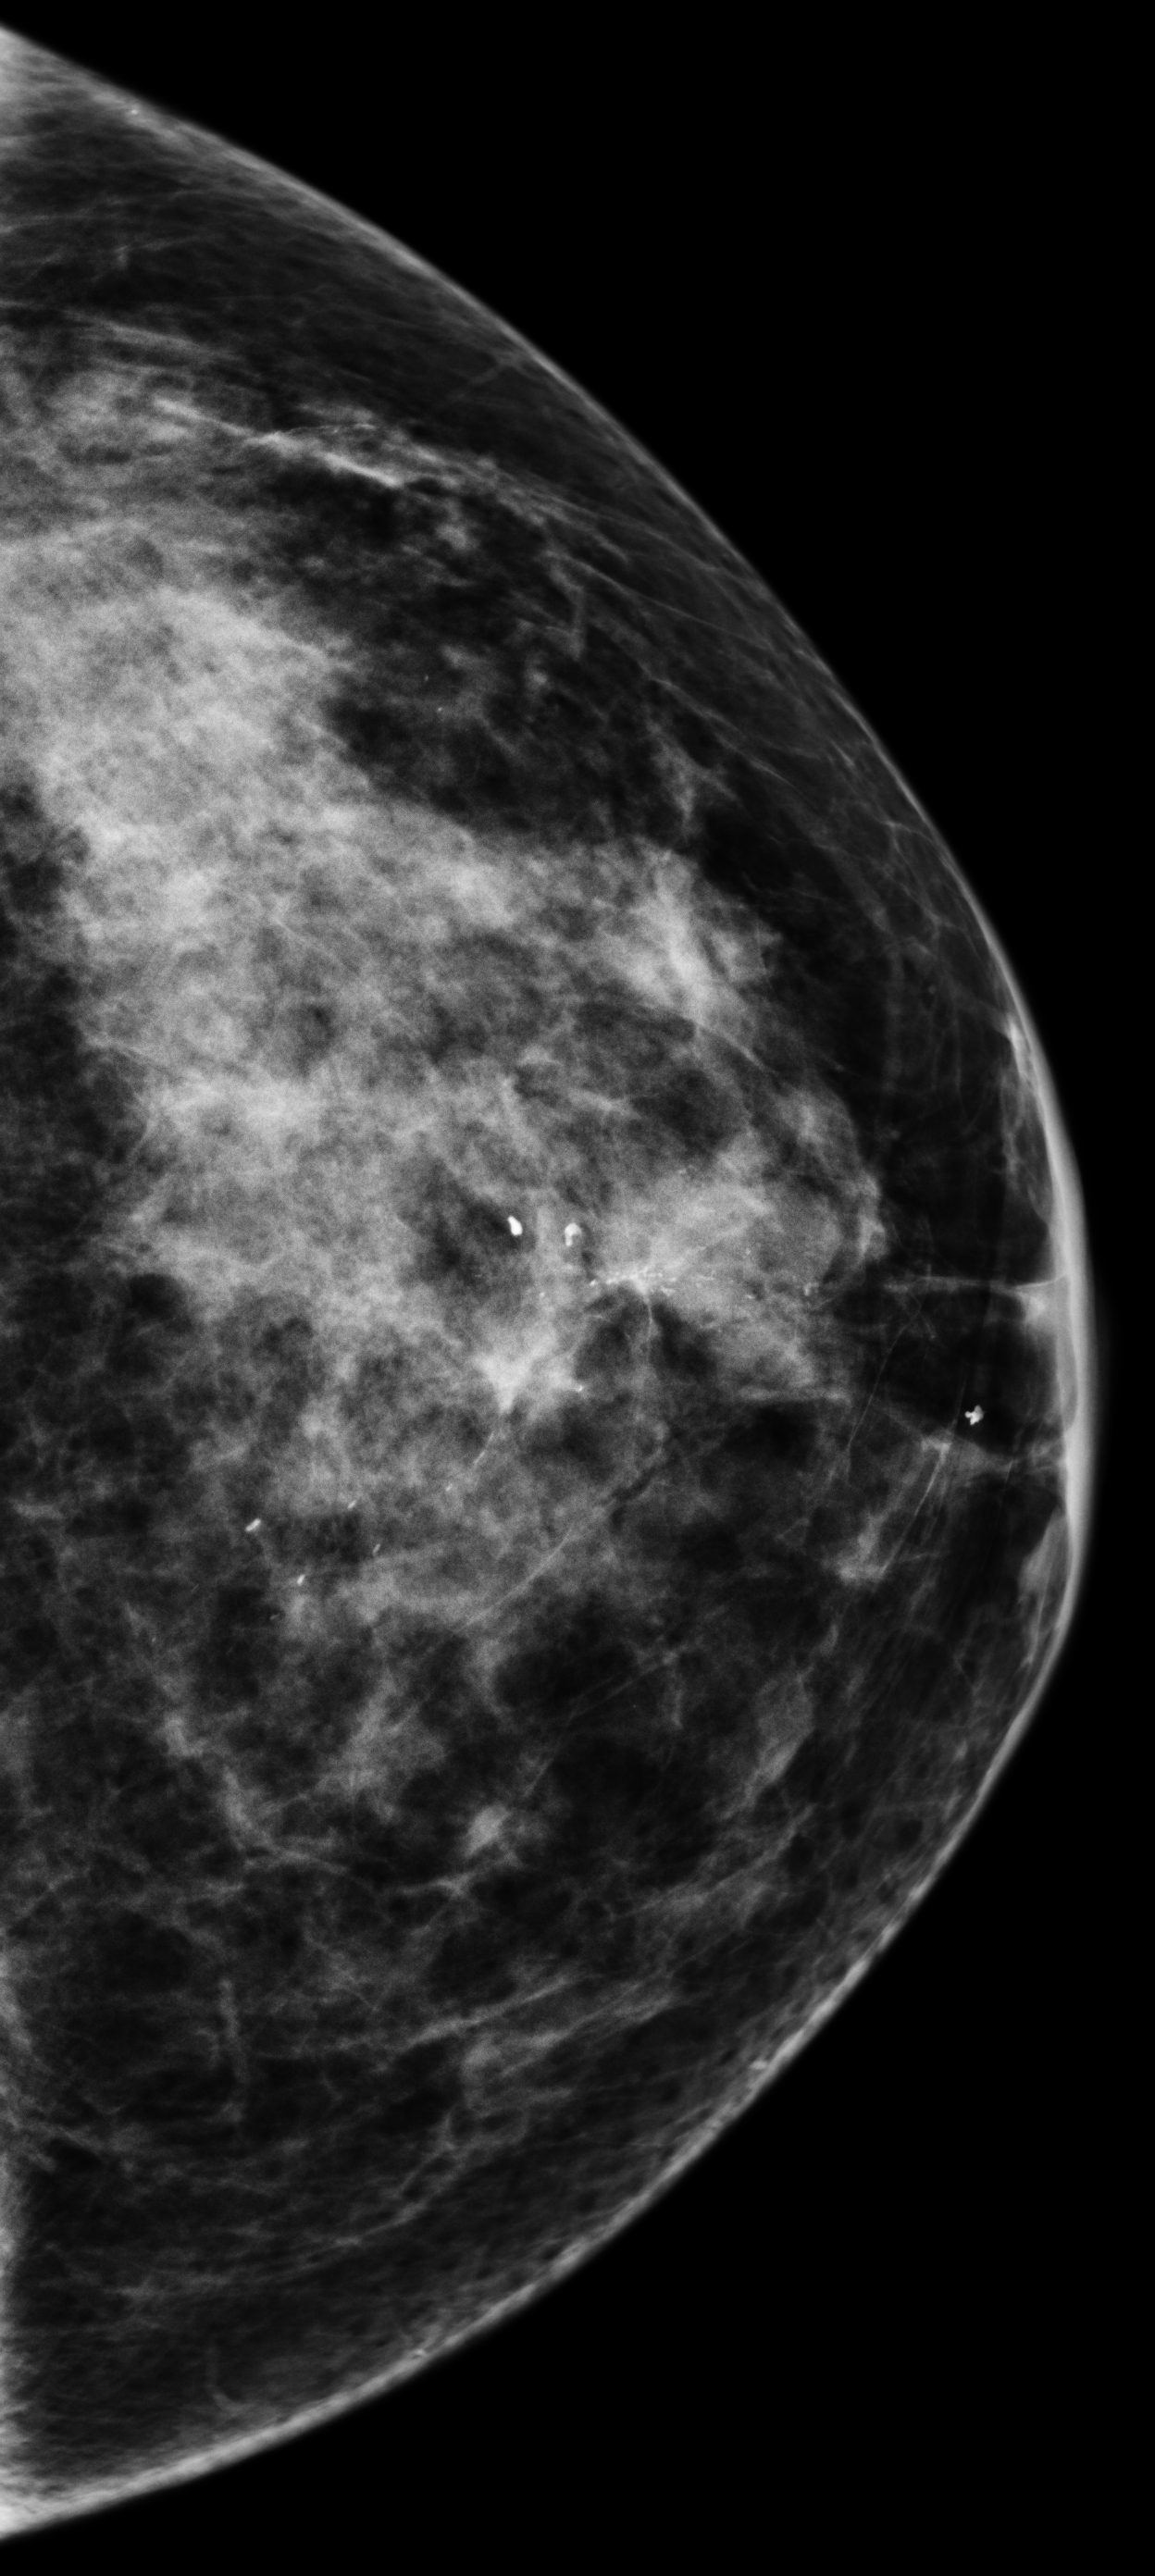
Digital mammography, left breast, CC projection.
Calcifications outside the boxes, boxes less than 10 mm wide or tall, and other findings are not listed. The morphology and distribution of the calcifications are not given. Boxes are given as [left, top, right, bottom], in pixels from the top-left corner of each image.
Marked in image 1: calcifications, at [391, 1140, 847, 1471].
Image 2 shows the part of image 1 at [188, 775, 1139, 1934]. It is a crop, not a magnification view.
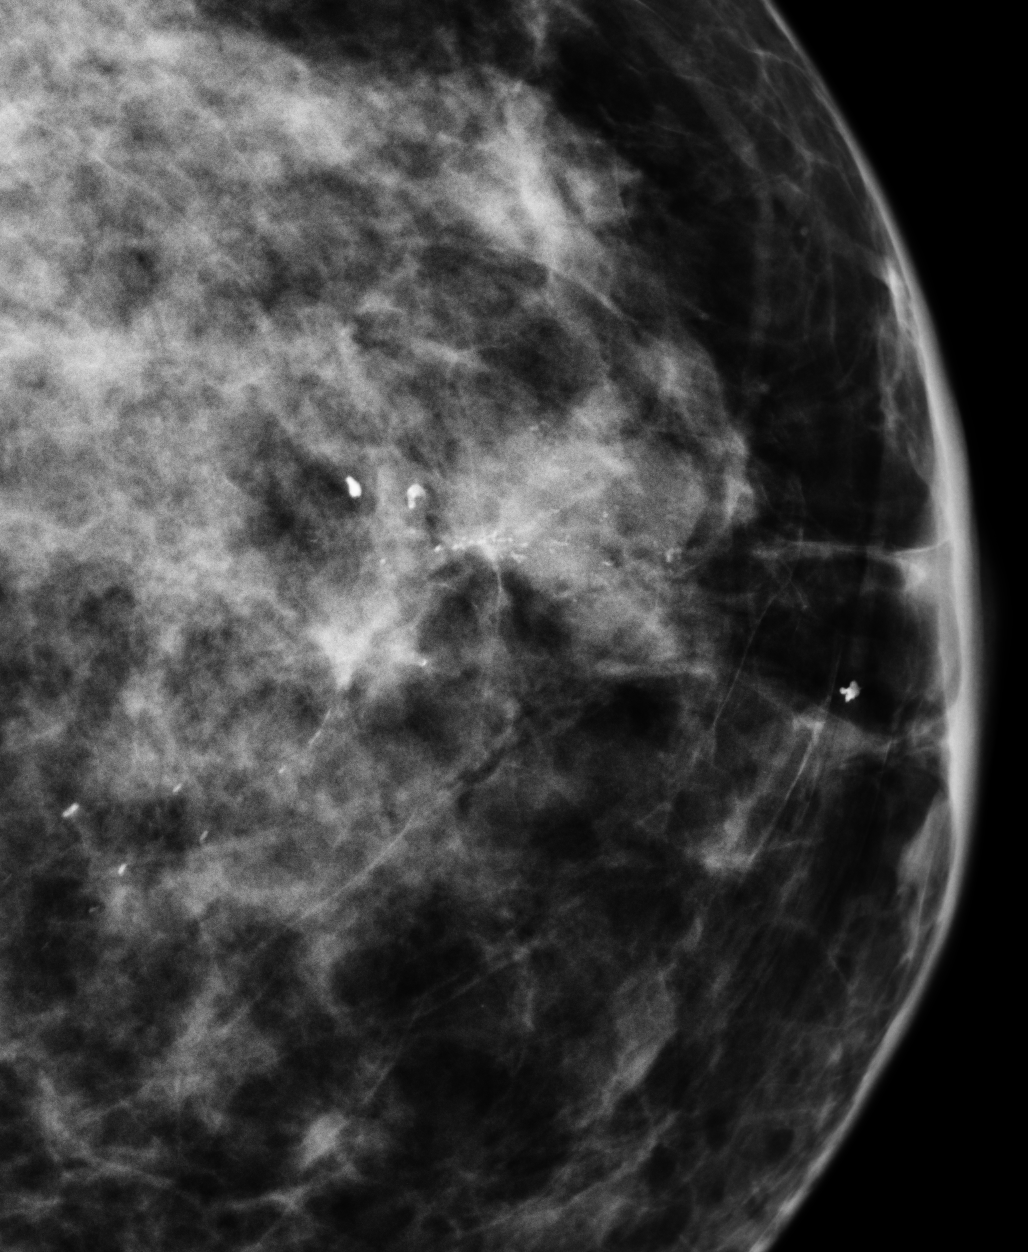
Within this crop (image 2) the box around the marked calcifications lies at [219, 394, 712, 752].